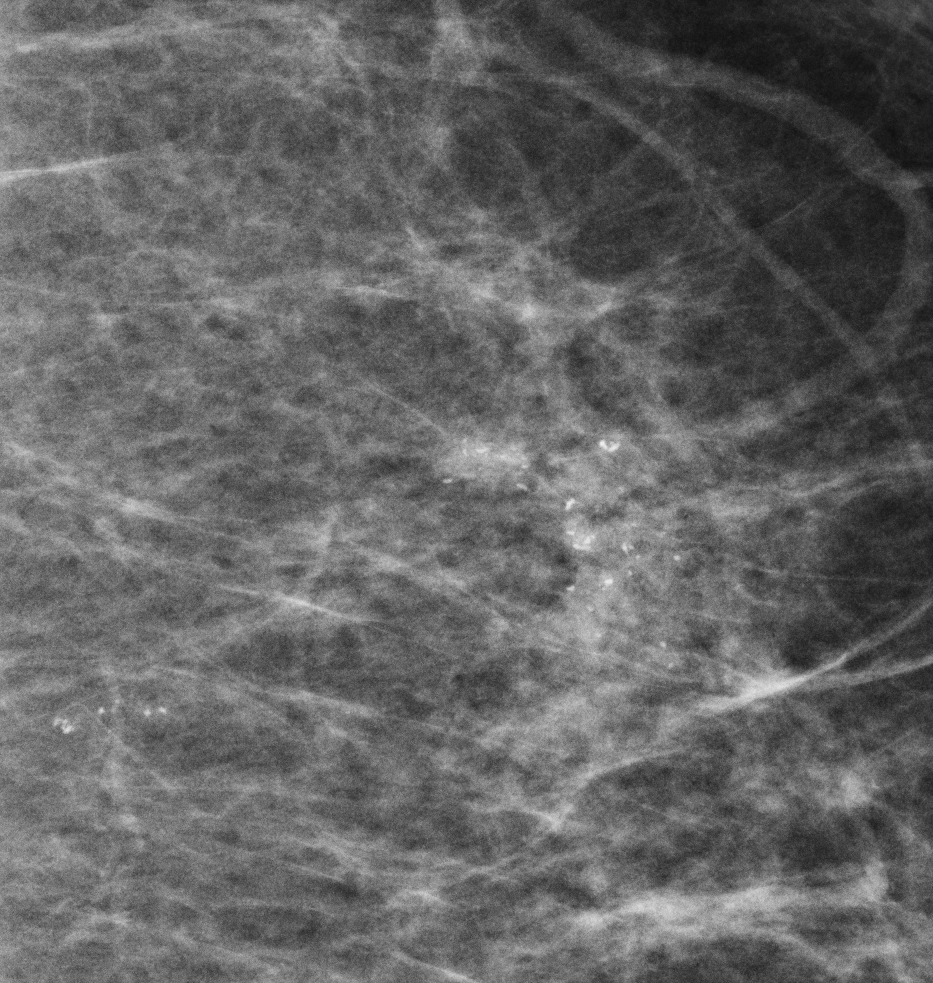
Cropped detail of a digital mammogram.
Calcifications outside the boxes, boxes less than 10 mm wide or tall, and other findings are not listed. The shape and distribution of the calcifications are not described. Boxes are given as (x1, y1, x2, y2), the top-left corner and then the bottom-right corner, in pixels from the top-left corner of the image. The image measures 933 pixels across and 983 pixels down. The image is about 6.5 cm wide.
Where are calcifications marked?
In the image, two boxes mark calcifications, at (30, 609, 243, 822) and (453, 349, 807, 703).
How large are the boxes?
Size of the boxes: about 15 x 15 mm and 25 x 25 mm (width x height).